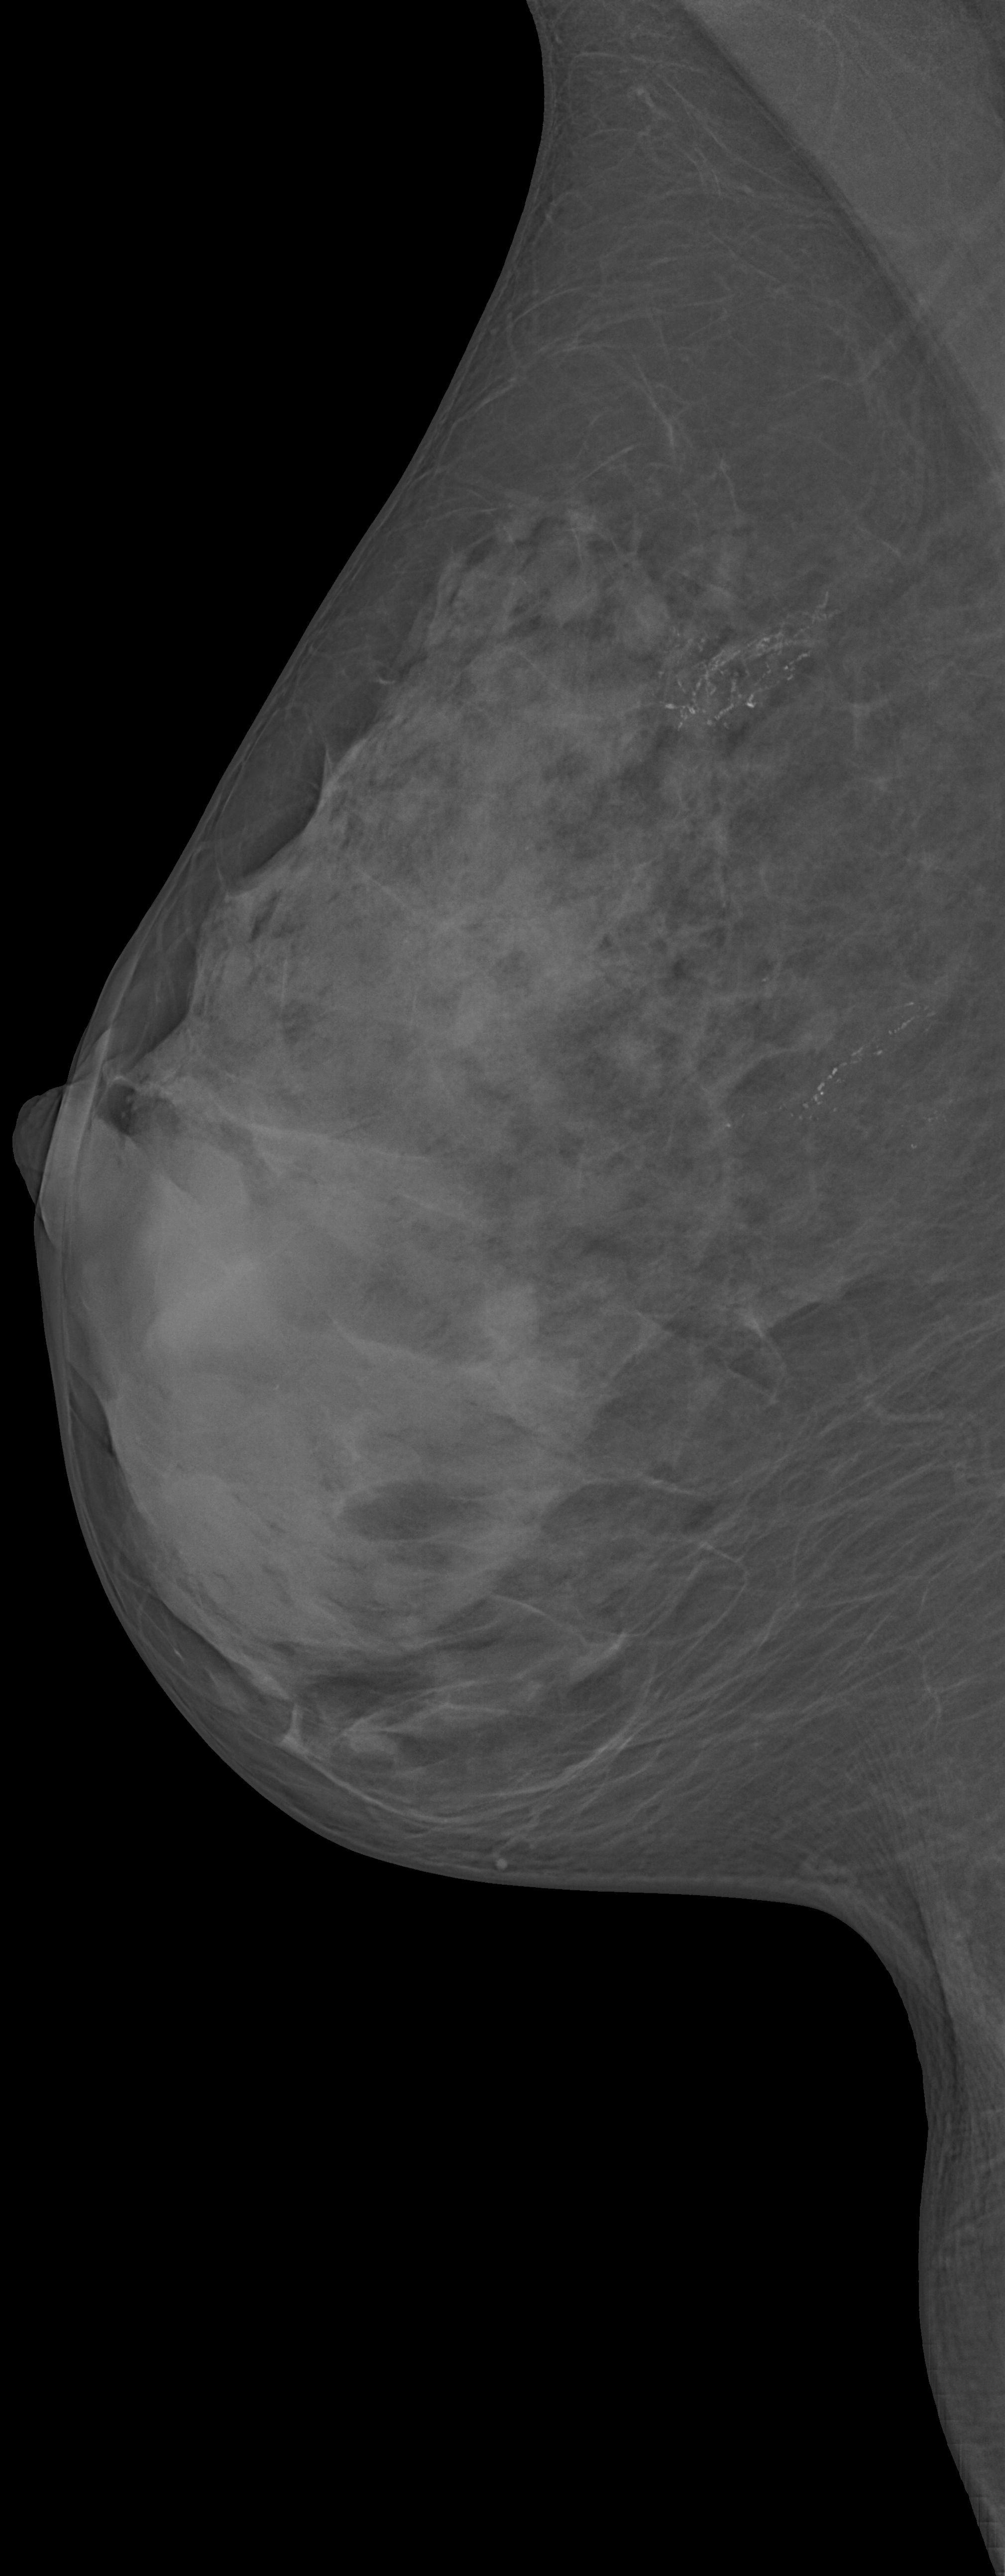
Mediolateral oblique view, right breast, digital mammogram.
Mammography unit: Philips.
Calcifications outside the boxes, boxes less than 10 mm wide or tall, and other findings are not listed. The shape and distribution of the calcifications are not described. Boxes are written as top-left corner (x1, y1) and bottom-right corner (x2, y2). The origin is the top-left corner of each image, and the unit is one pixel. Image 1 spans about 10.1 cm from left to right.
{"image": 1, "finding": "microcalcifications", "boxes": [{"x1": 629, "y1": 581, "x2": 844, "y2": 749}, {"x1": 706, "y1": 984, "x2": 956, "y2": 1162}], "box_sizes": ["22 x 17 mm", "25 x 18 mm"]}
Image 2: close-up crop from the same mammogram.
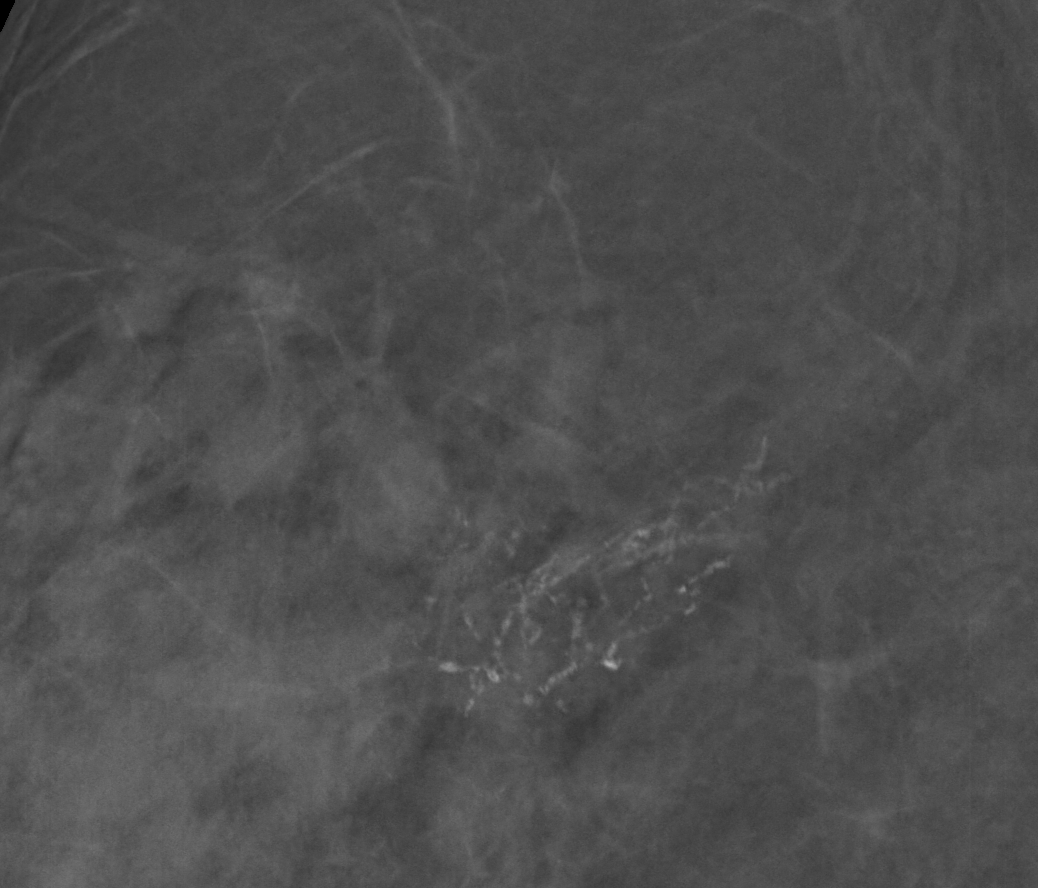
{"image": 2, "finding": "microcalcifications", "boxes": [{"x1": 366, "y1": 415, "x2": 798, "y2": 753}]}
{"image": 2, "shows_boxes_of_image_1": "first"}
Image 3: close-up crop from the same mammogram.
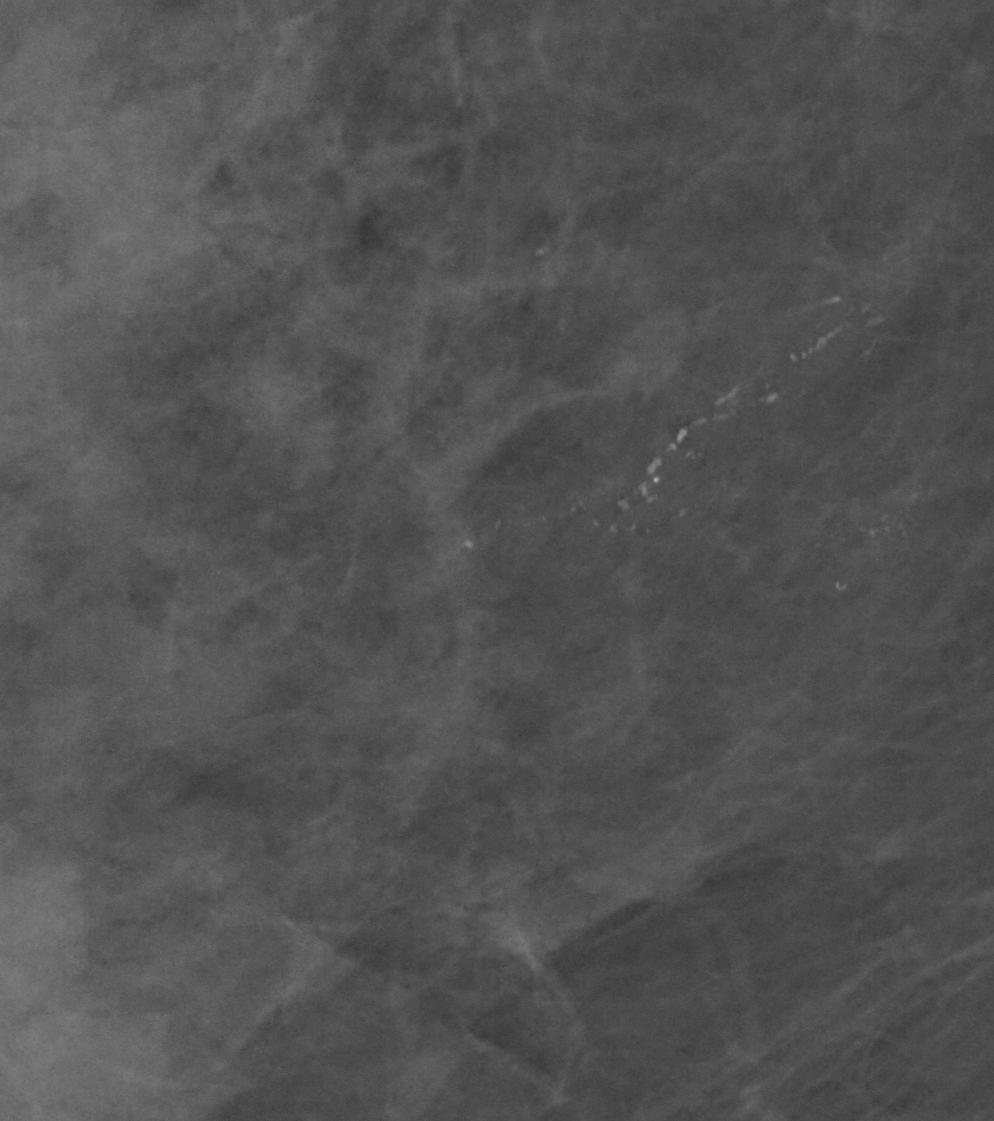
{"image": 3, "finding": "microcalcifications", "boxes": [{"x1": 424, "y1": 261, "x2": 926, "y2": 618}]}
{"image": 3, "shows_boxes_of_image_1": "second"}